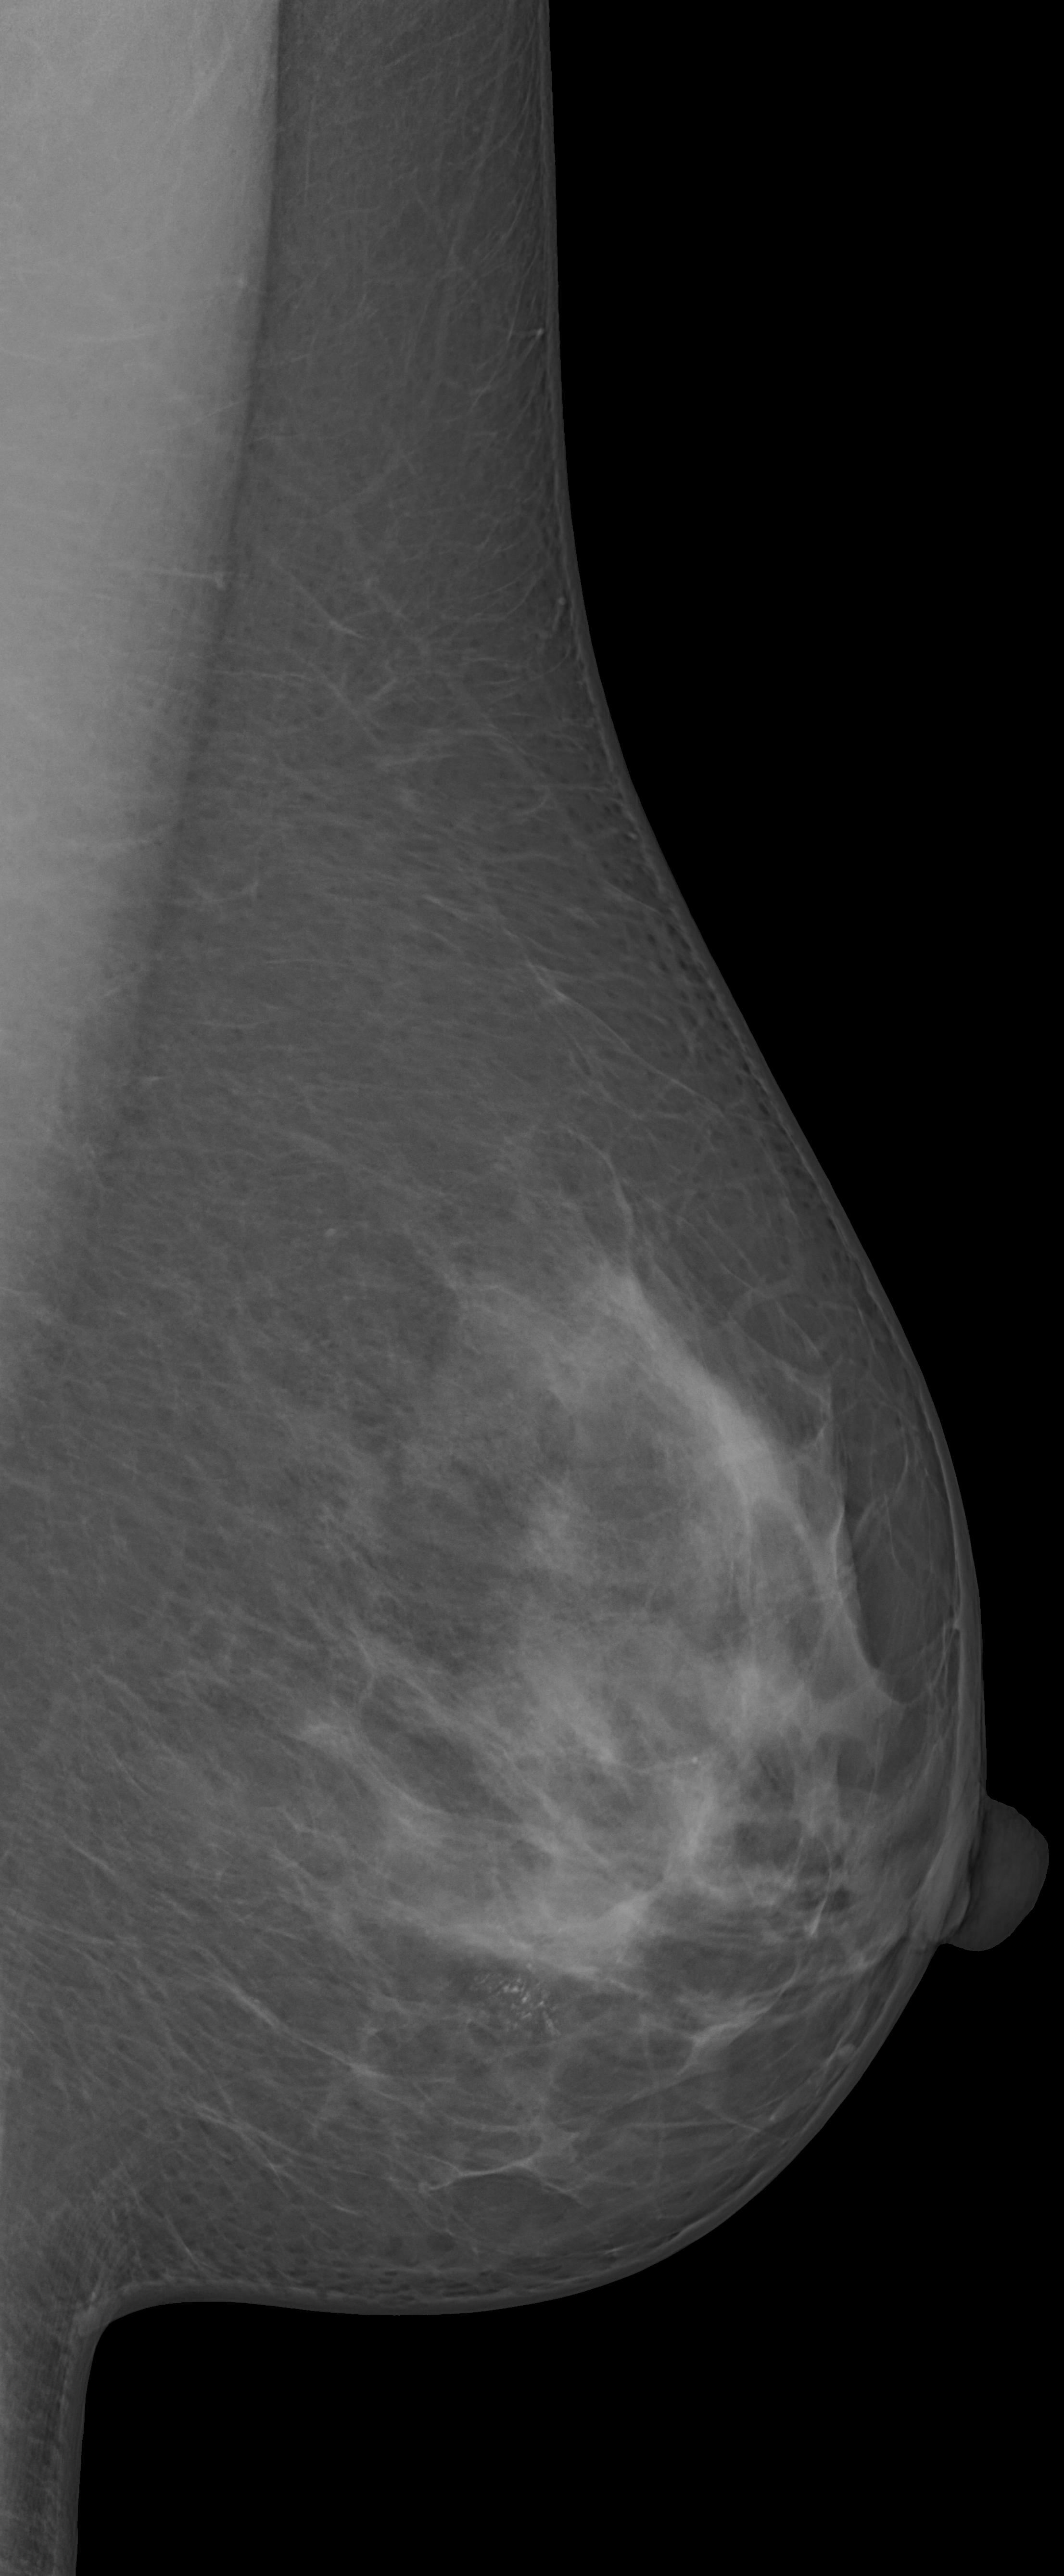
Digital mammography, left breast, MLO projection.
Mammography unit: Philips.
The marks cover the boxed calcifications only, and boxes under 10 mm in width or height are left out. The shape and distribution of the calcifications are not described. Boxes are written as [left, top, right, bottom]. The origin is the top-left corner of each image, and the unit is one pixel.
Calcifications are marked in image 1 (one box): [374, 1907, 597, 2051].
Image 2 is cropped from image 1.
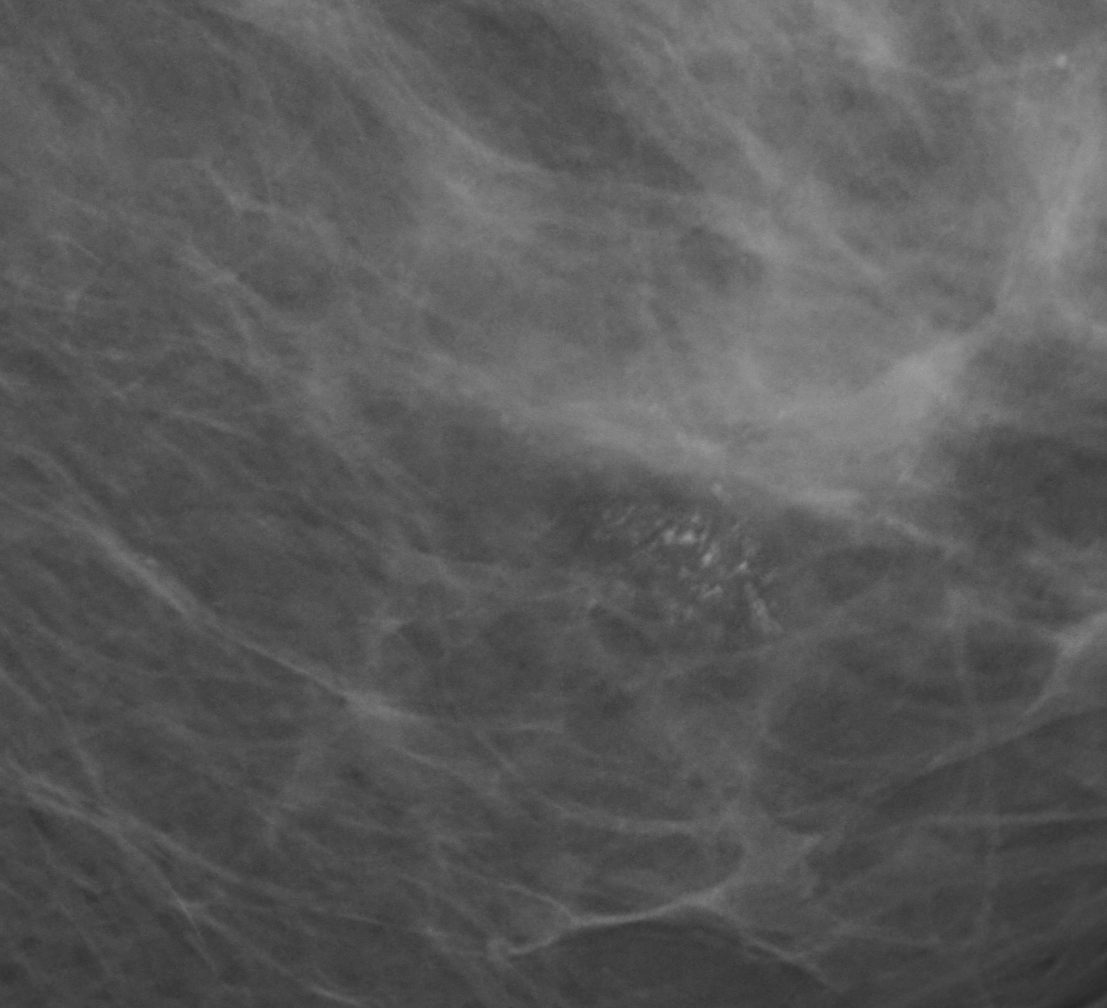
Calcifications are marked in image 2 (one box): [395, 367, 858, 665].